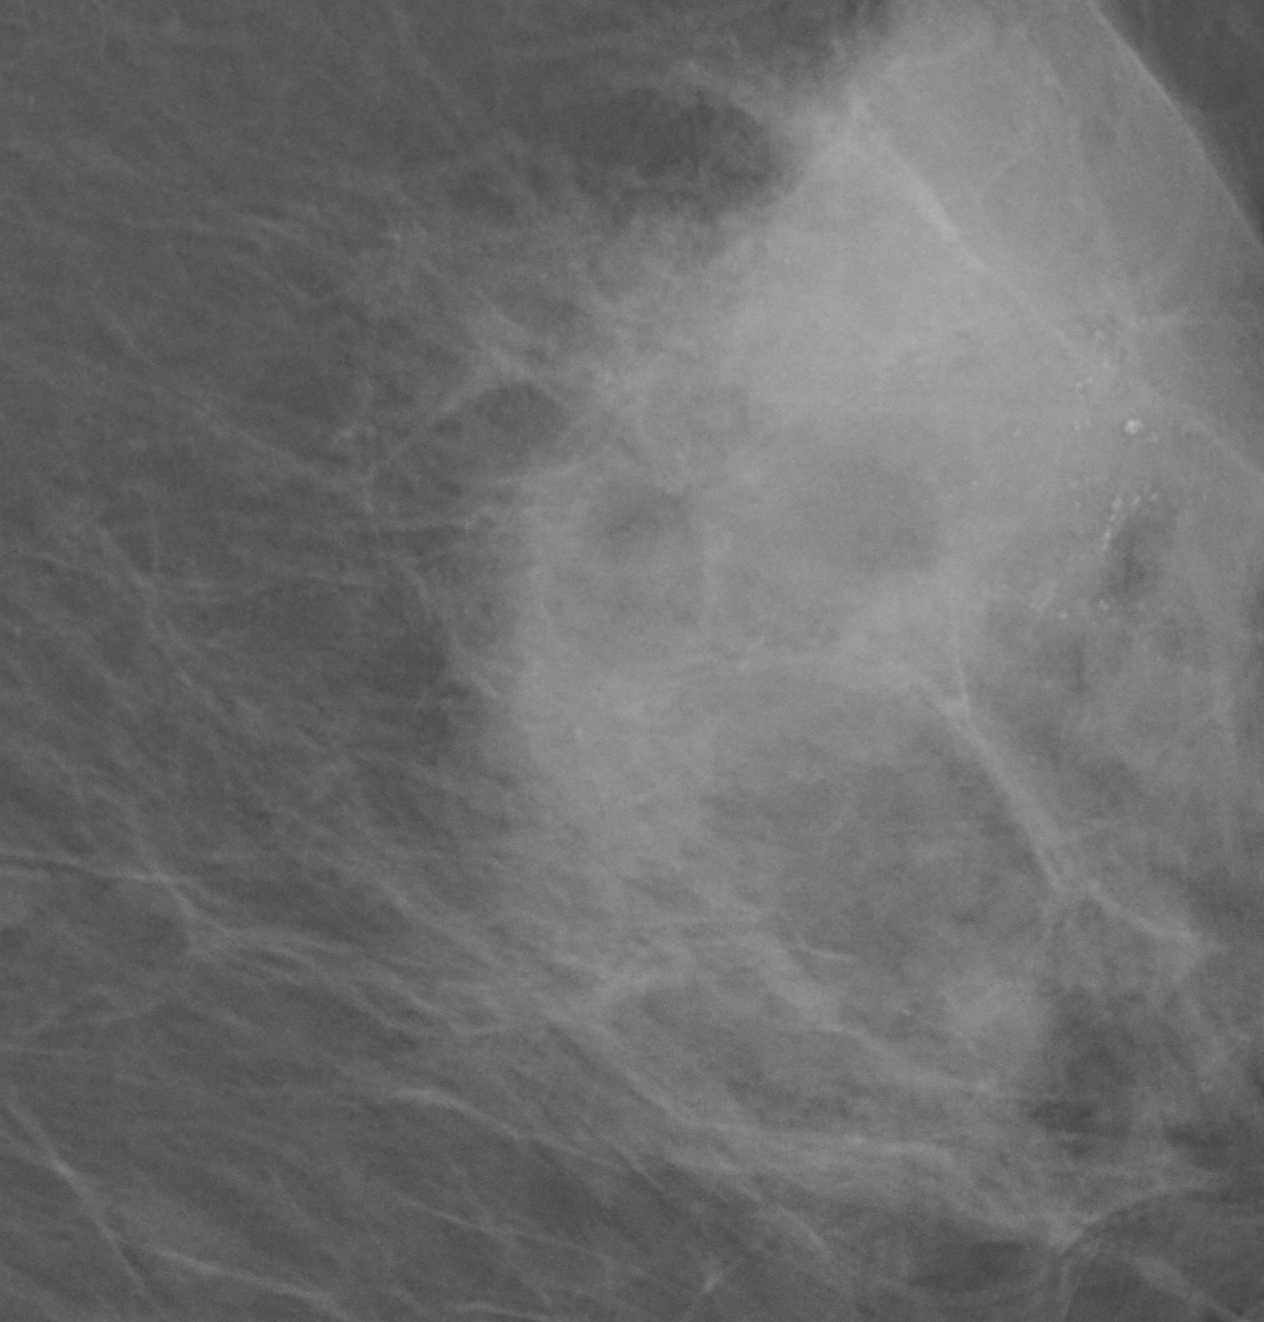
Part of a mammogram, cropped from the full view.
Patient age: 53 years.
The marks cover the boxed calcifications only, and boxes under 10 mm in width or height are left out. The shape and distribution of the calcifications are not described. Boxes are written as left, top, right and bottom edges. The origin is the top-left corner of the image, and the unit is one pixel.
Marked microcalcifications: {"left": 1005, "top": 332, "right": 1214, "bottom": 663}